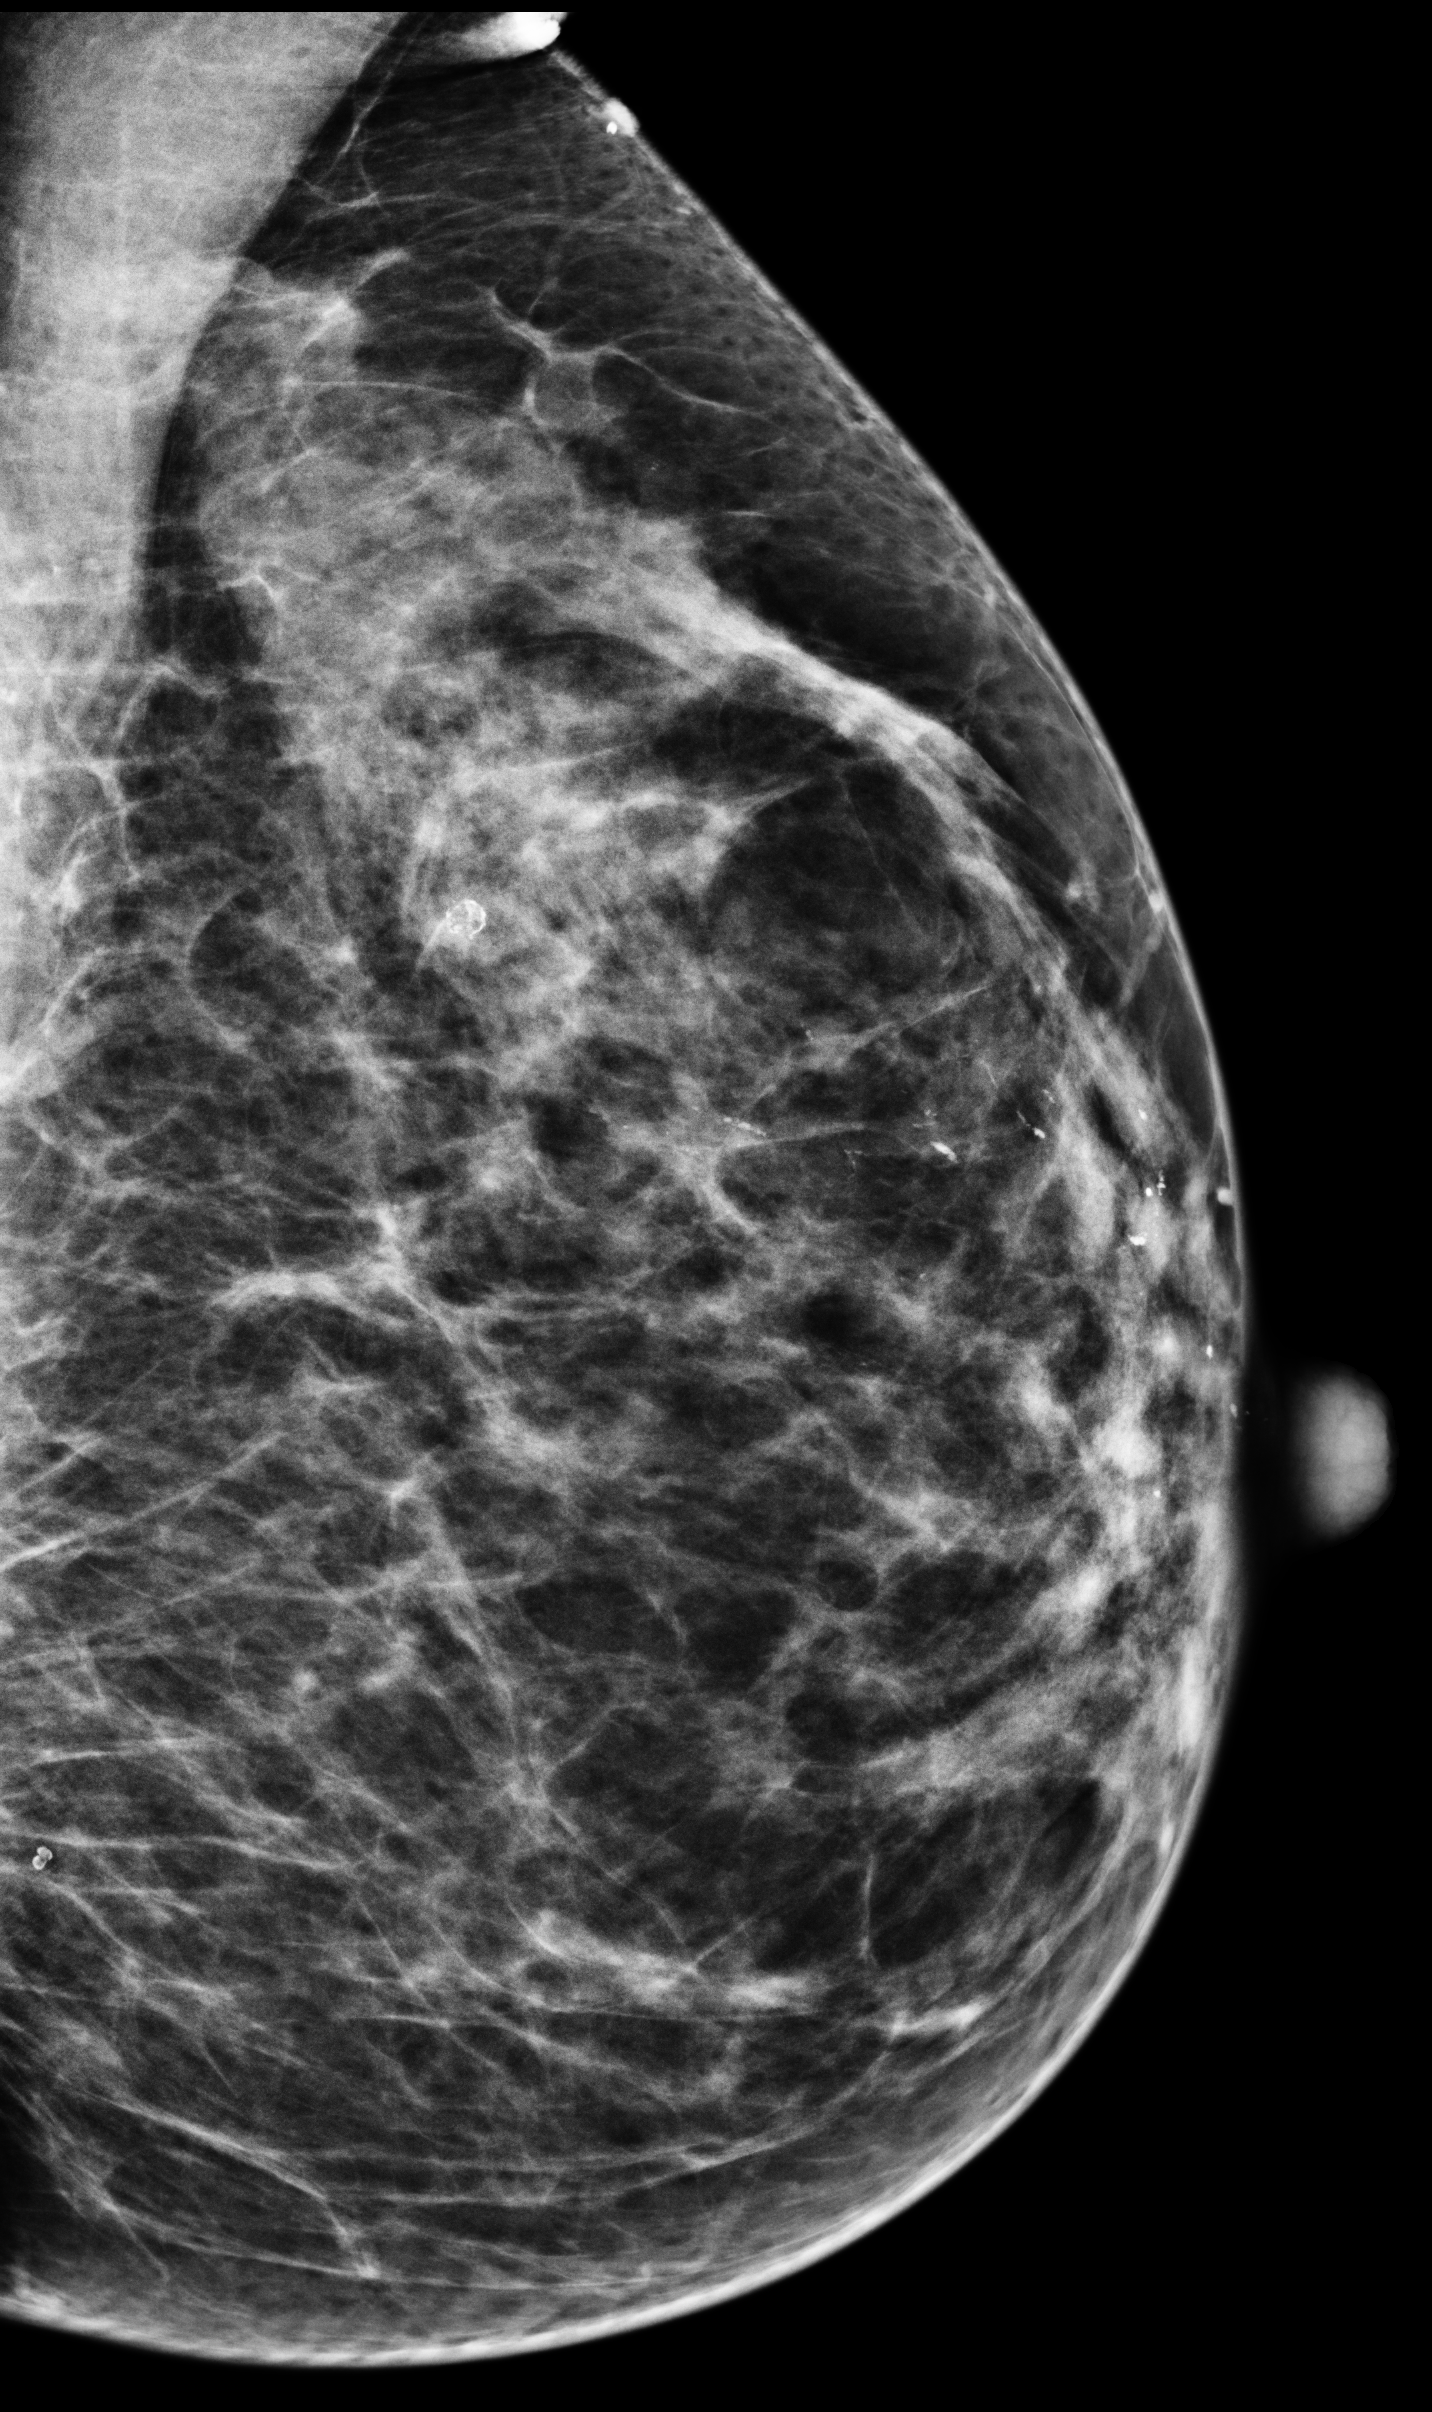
Left MLO mammogram.
The image comes from a Hologic system.
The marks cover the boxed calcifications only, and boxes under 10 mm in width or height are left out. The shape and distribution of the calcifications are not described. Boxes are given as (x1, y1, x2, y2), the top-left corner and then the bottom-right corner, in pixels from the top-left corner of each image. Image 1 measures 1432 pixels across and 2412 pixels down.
Marked in image 1: microcalcifications, at (596, 1051, 1183, 1260).
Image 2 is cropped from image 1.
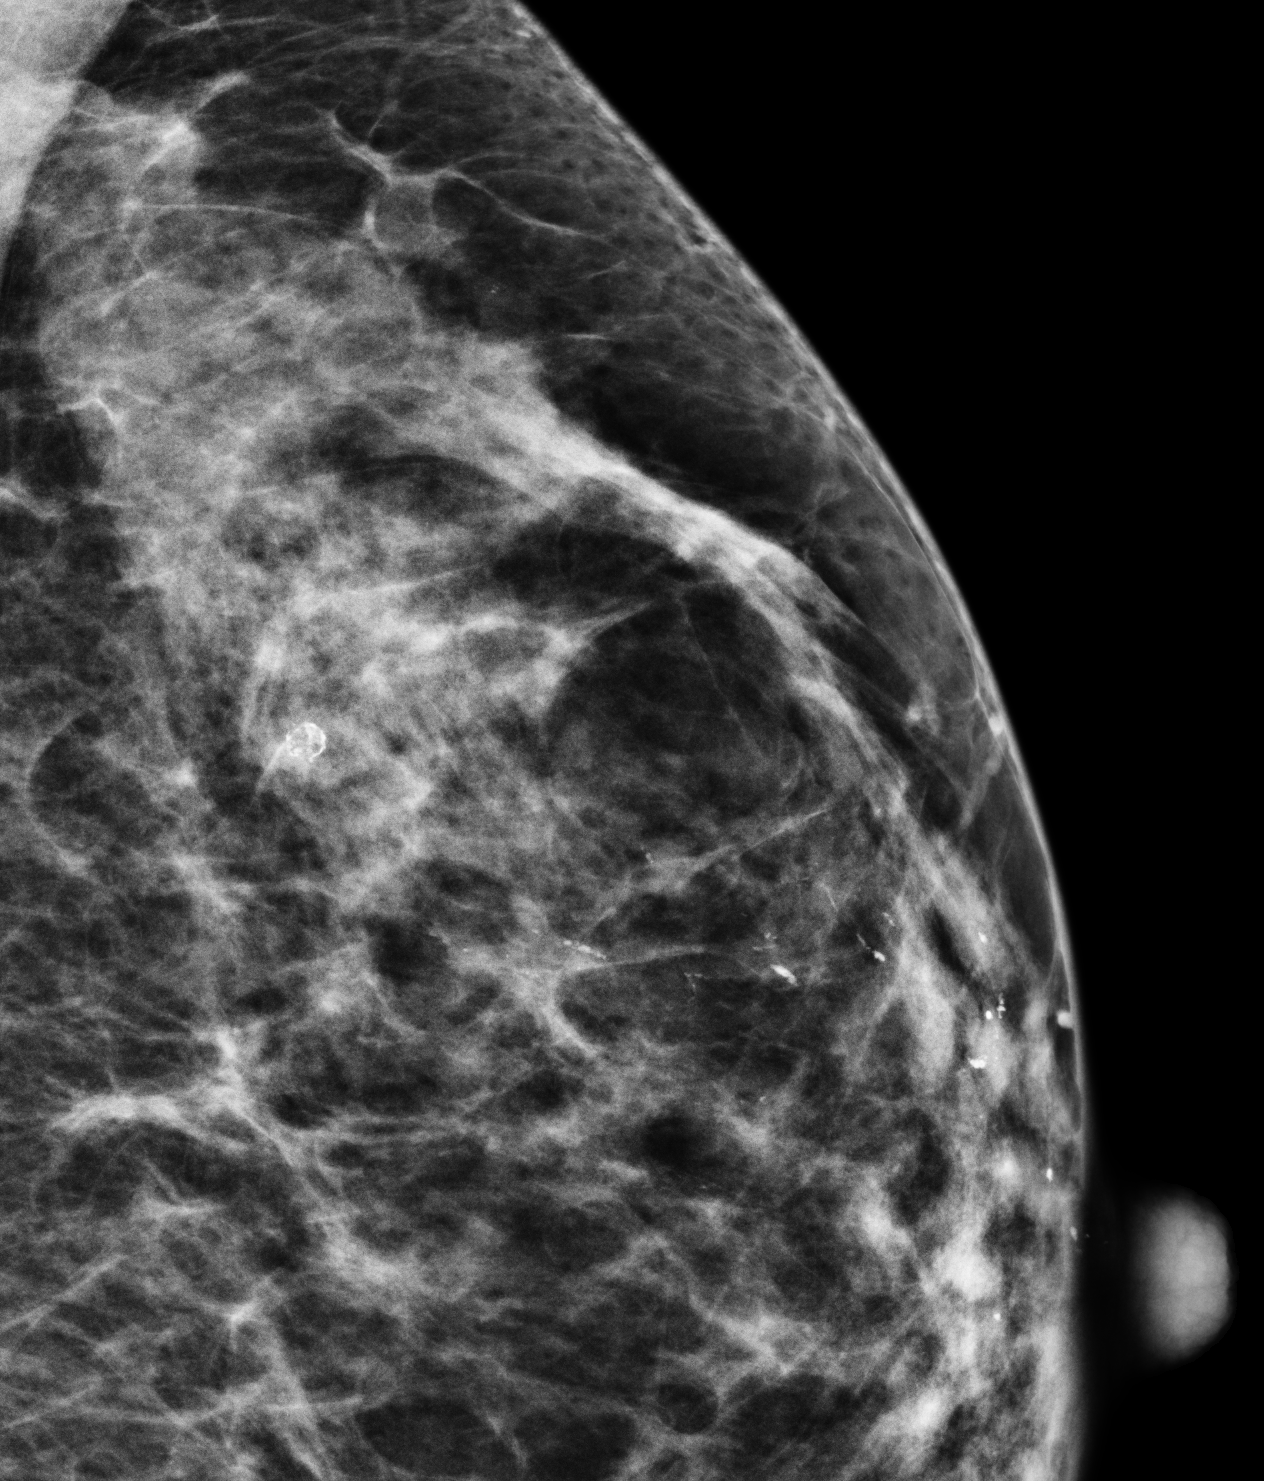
The radiologists marked microcalcifications in image 2: (436, 874, 1023, 1083).